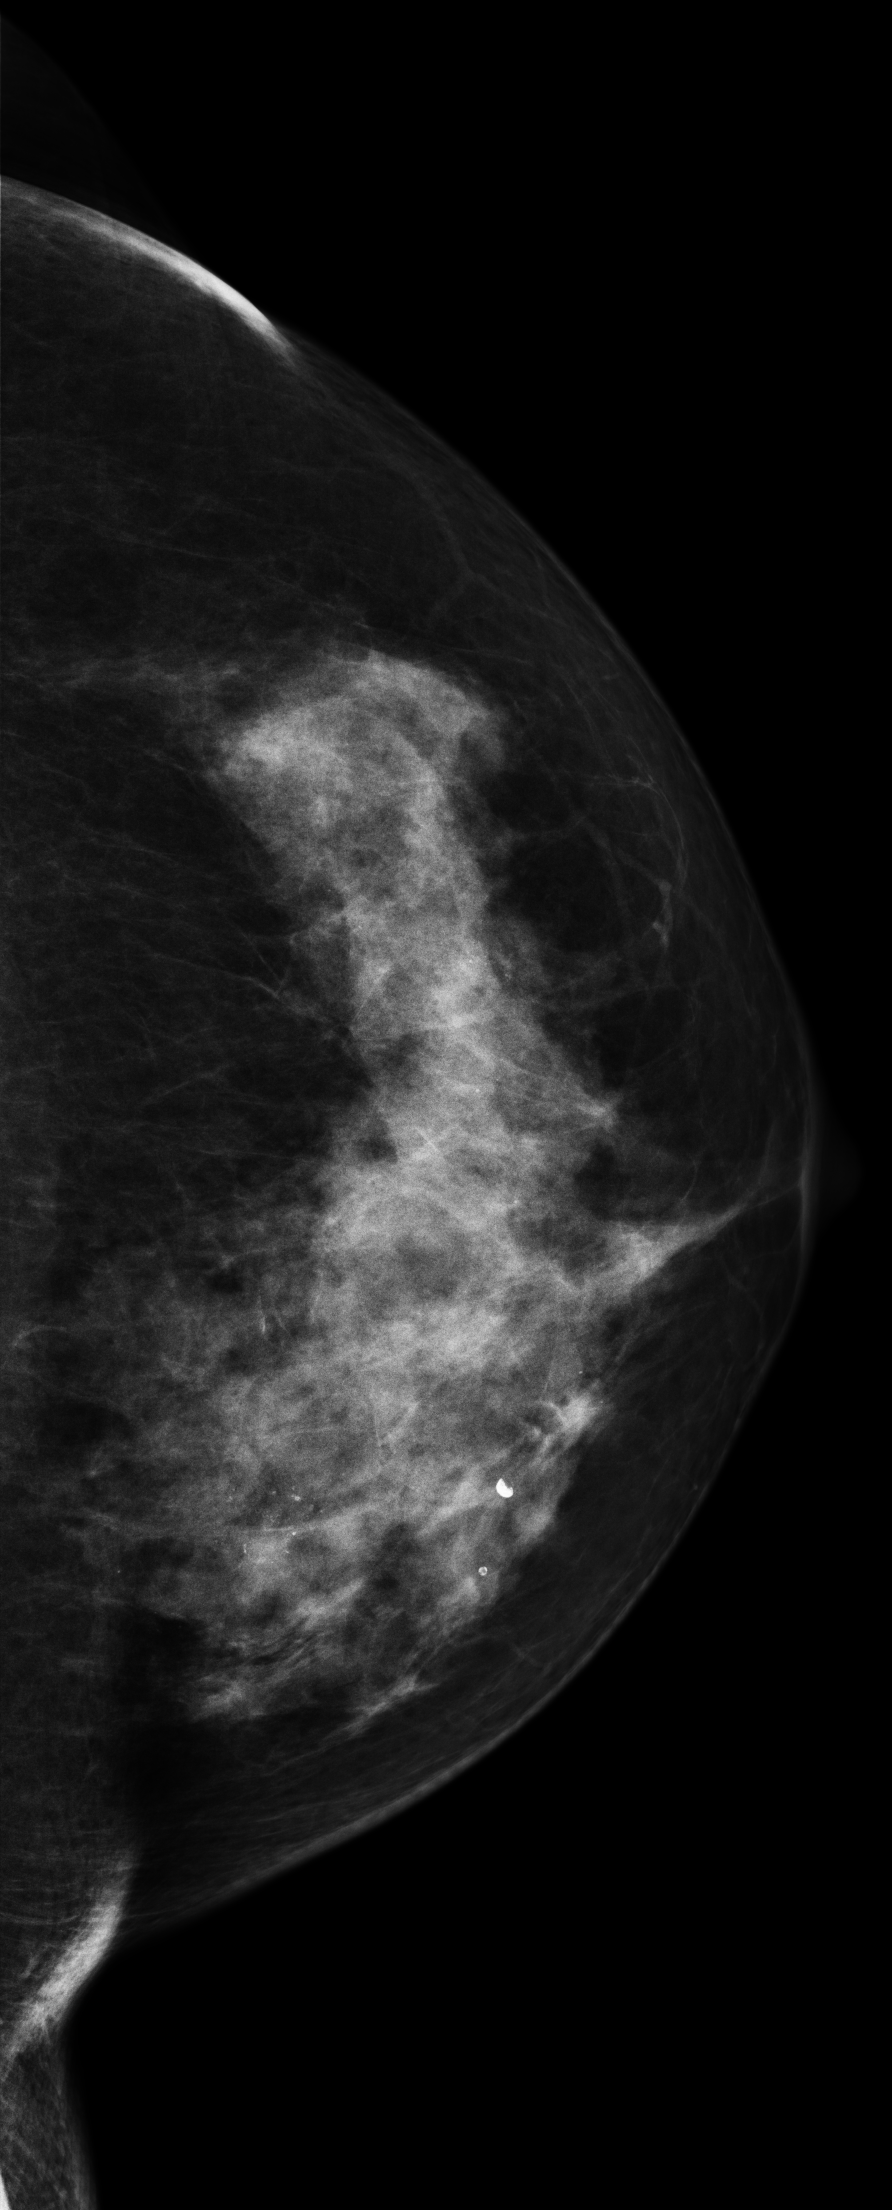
Craniocaudal (CC) view, left breast, digital mammogram.
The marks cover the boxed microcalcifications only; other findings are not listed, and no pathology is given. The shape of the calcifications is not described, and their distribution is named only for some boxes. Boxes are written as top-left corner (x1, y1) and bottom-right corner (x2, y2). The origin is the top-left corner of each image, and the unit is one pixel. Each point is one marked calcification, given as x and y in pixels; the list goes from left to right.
In image 1, one box marks a cluster of microcalcifications, at {"x1": 186, "y1": 1462, "x2": 335, "y2": 1588}.
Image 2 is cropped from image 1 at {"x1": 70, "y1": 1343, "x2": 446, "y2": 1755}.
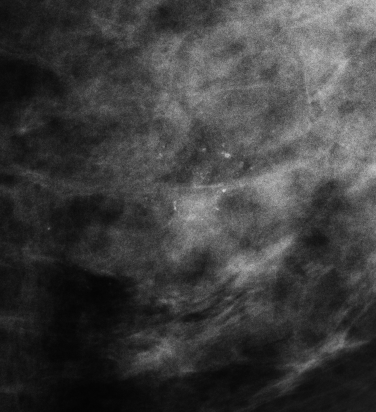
Marked in image 2: a cluster of microcalcifications, at {"x1": 116, "y1": 119, "x2": 265, "y2": 245}.
11 individual microcalcifications are marked in image 2: {"x": 160, "y": 155}, {"x": 163, "y": 146}, {"x": 175, "y": 208}, {"x": 202, "y": 219}, {"x": 203, "y": 149}, {"x": 216, "y": 208}, {"x": 223, "y": 144}, {"x": 223, "y": 190}, {"x": 227, "y": 155}, {"x": 241, "y": 164}, {"x": 251, "y": 168}.